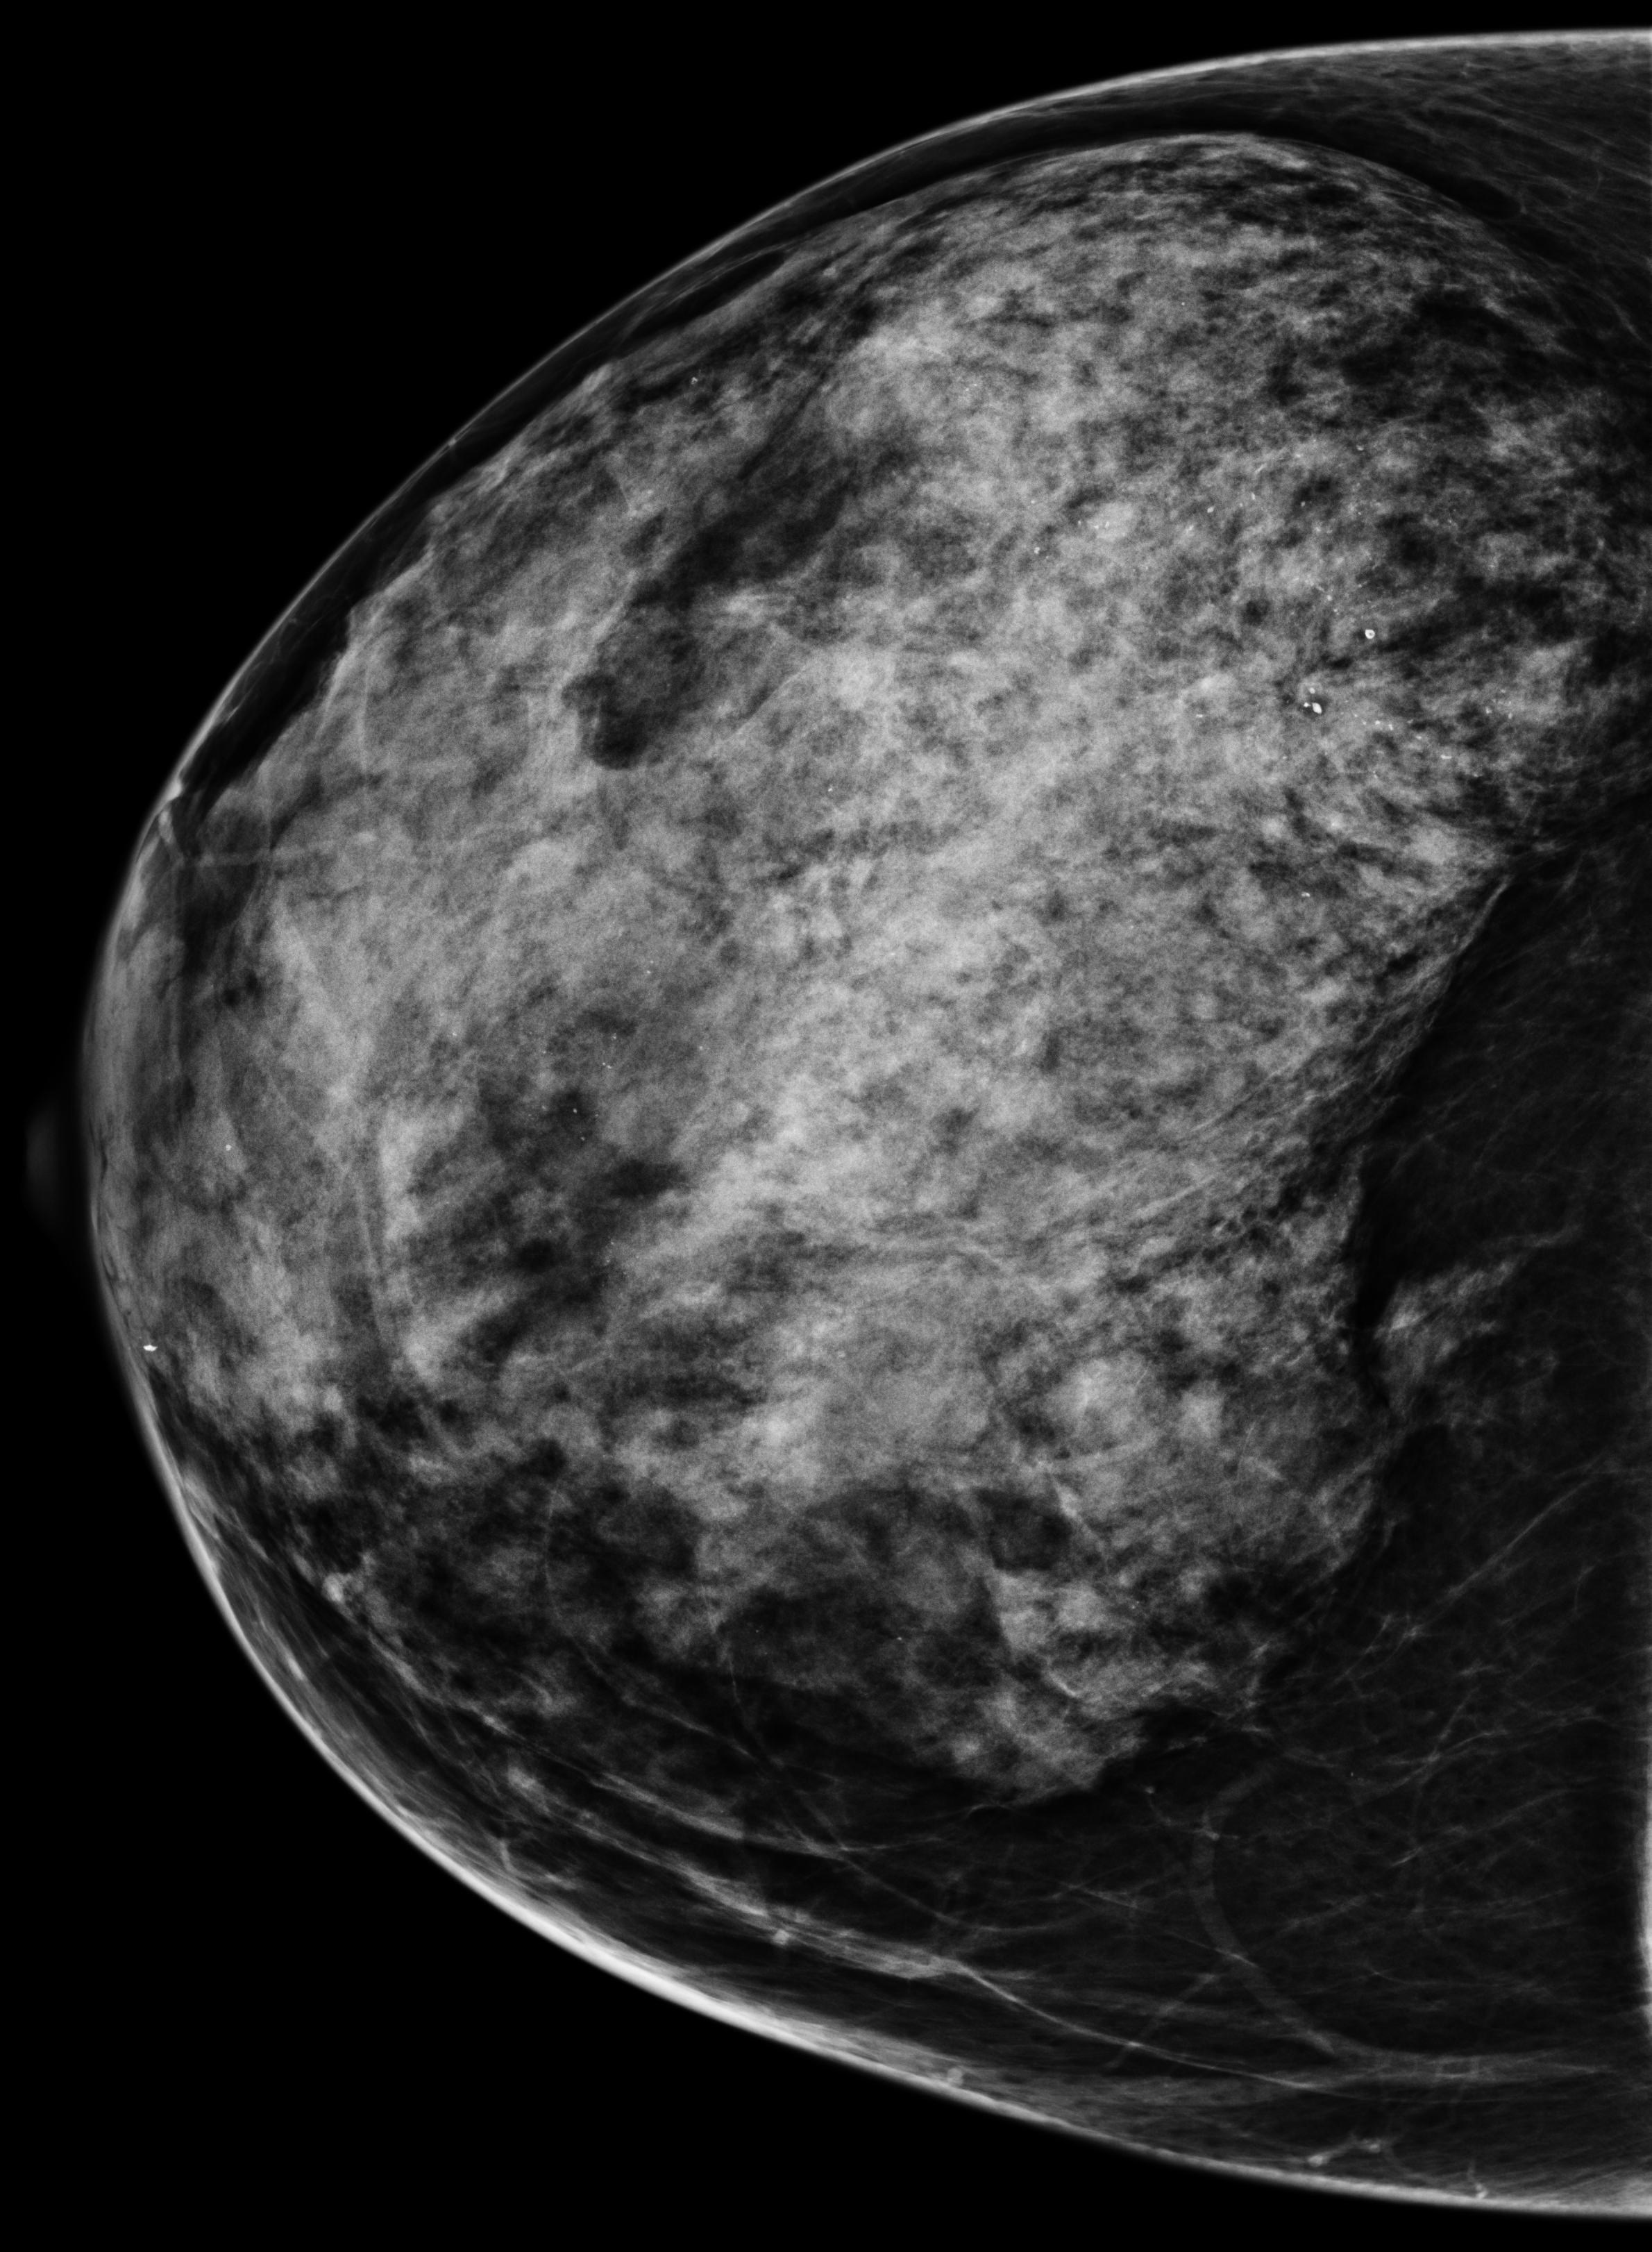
This is the craniocaudal view of the right breast.
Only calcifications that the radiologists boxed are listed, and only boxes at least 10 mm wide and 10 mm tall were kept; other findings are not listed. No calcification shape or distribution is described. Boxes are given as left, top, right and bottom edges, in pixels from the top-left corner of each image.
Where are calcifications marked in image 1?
Calcifications are marked in image 1 (two boxes): {"left": 504, "top": 956, "right": 682, "bottom": 1173} and {"left": 1018, "top": 442, "right": 1565, "bottom": 846}.
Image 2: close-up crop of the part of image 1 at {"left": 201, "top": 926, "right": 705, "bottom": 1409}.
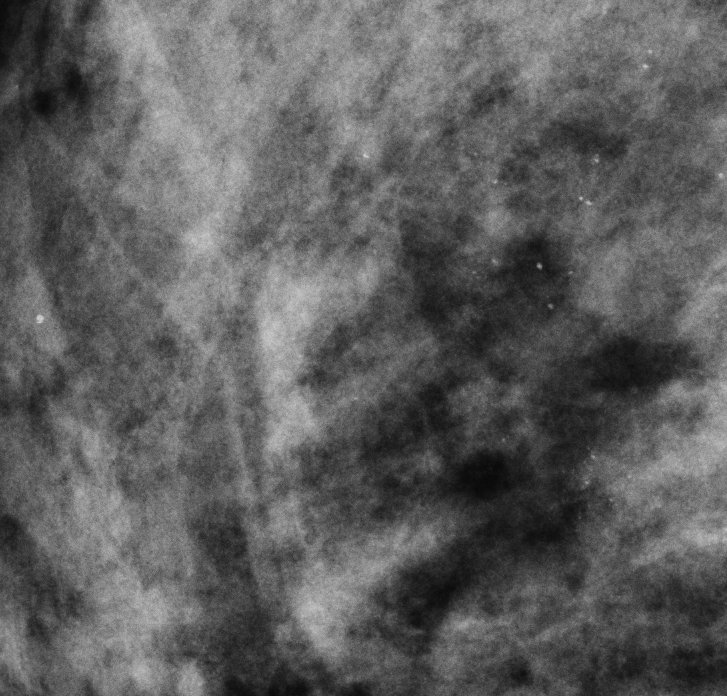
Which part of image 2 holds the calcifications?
Marked in image 2: calcifications, at {"left": 437, "top": 43, "right": 694, "bottom": 355}.
Image 2 contains the first of the boxes listed for image 1.
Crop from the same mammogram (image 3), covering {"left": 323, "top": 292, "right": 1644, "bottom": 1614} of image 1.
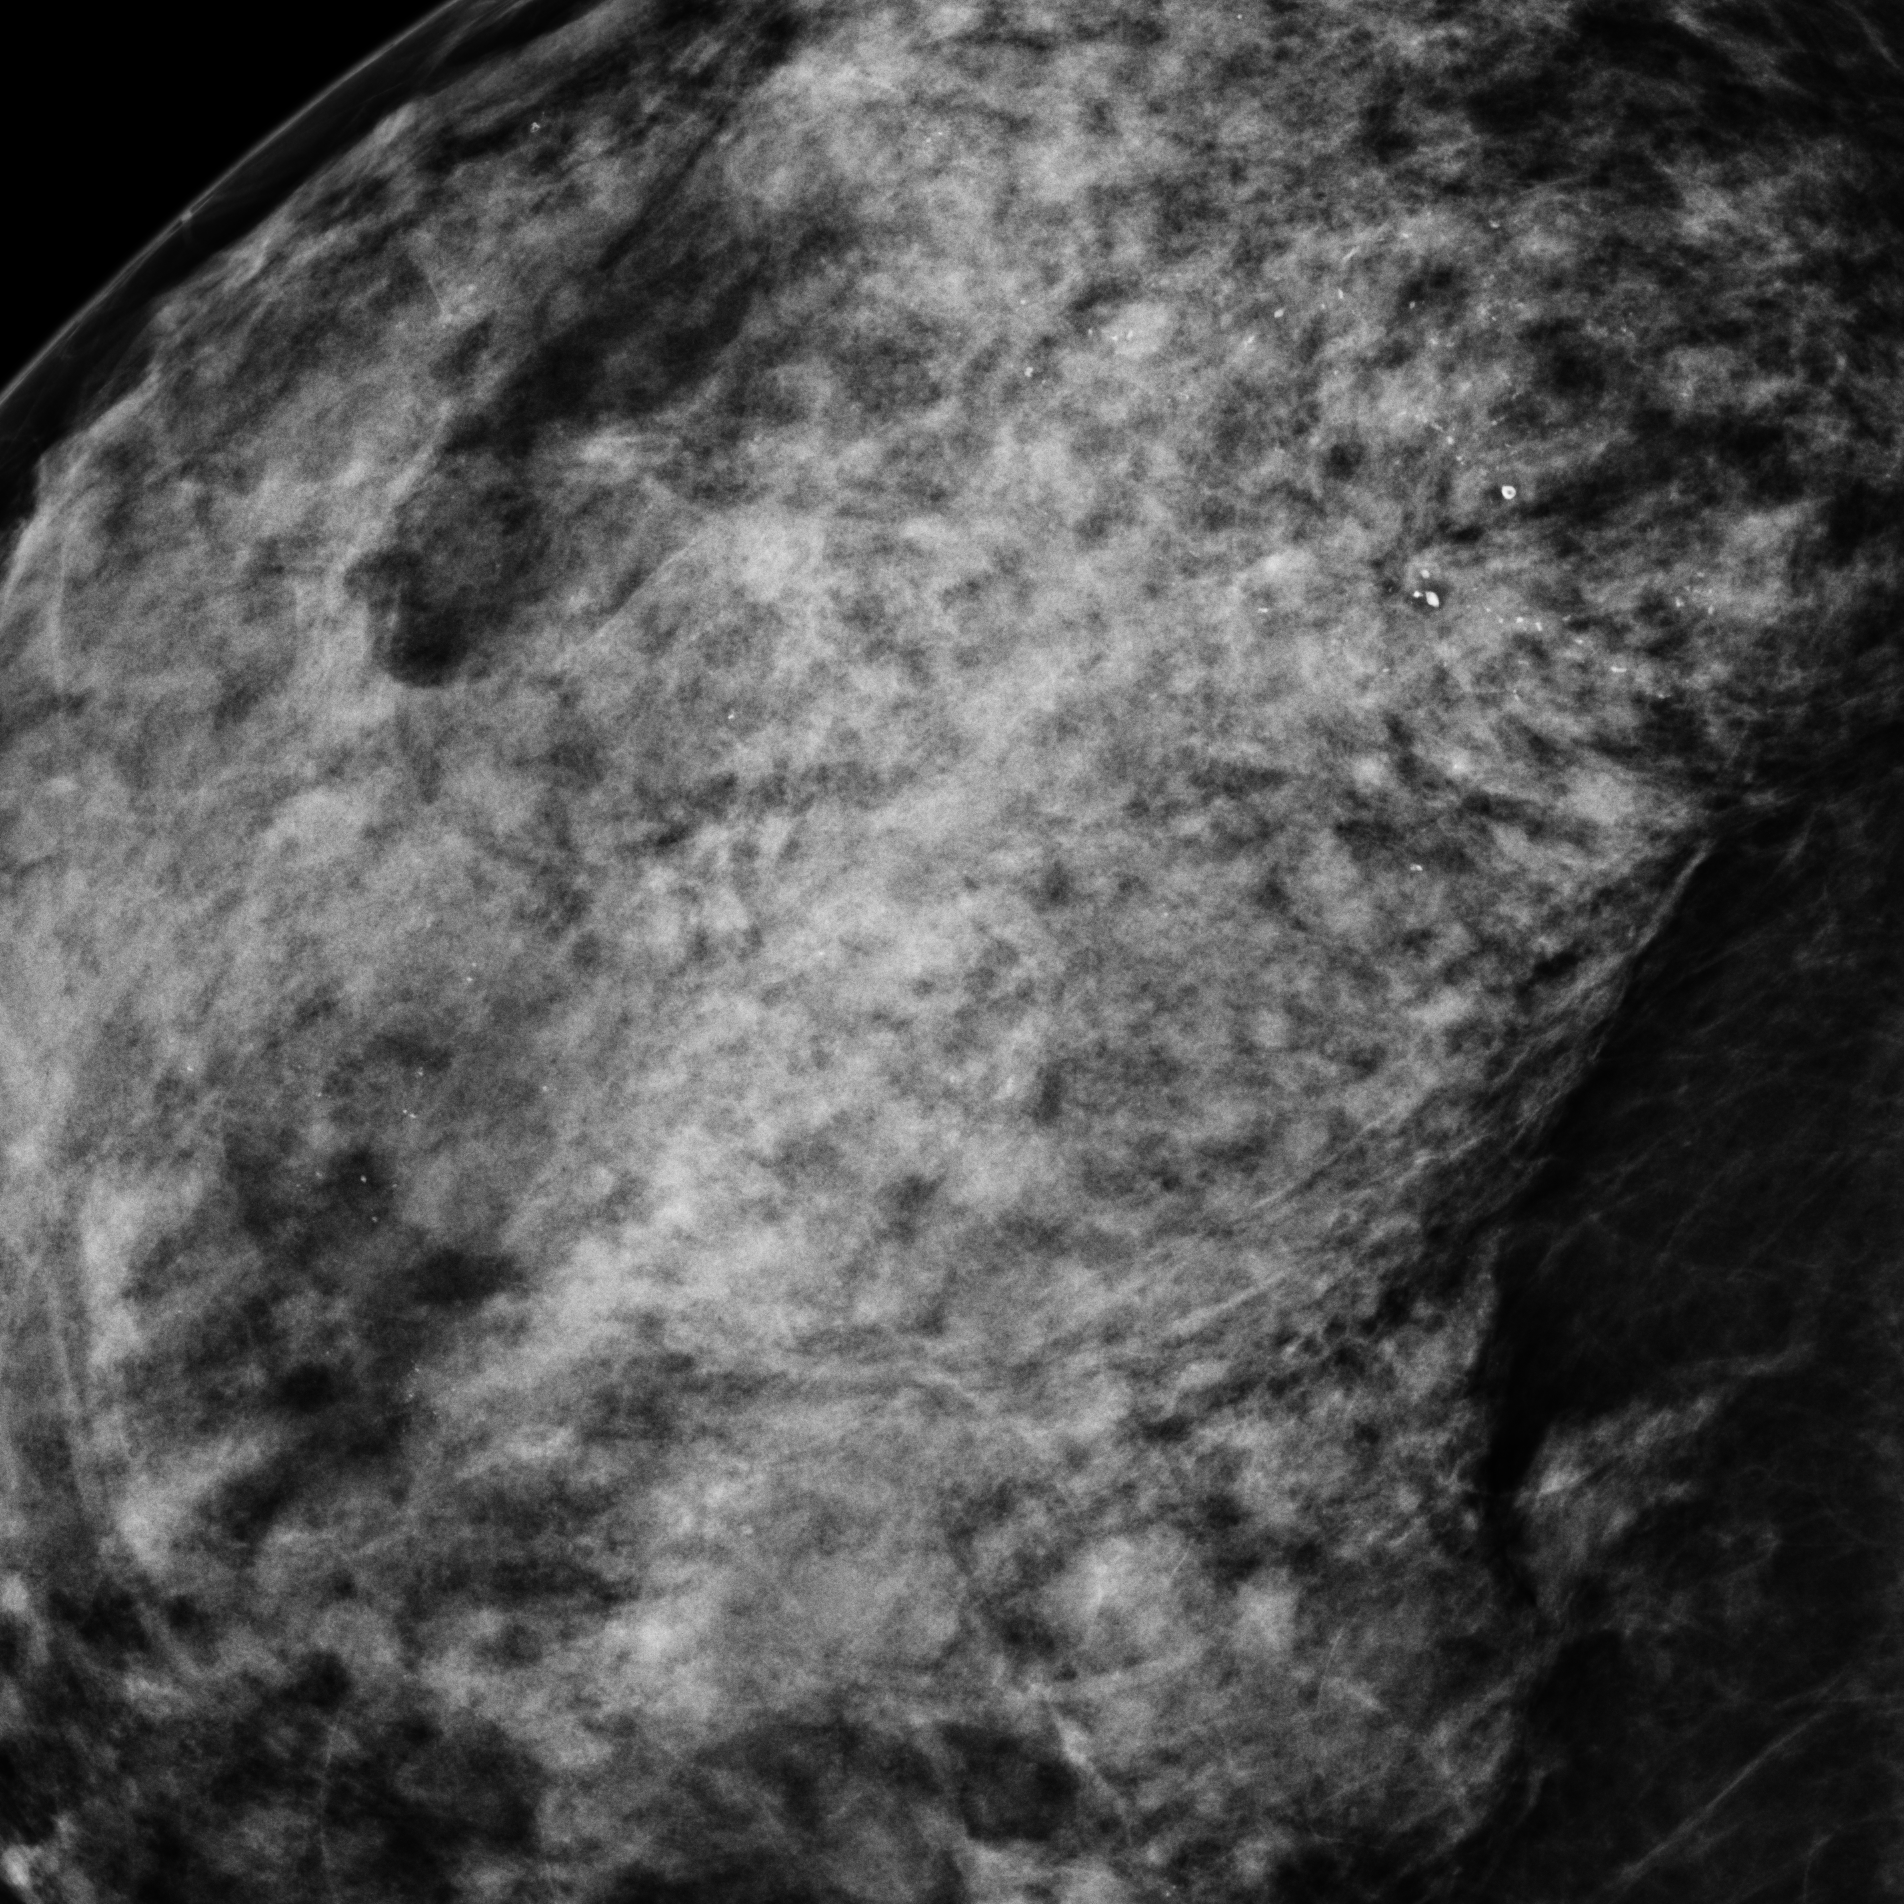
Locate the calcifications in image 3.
The marked calcifications lie within {"left": 261, "top": 956, "right": 518, "bottom": 1268} and {"left": 1001, "top": 216, "right": 1789, "bottom": 798} in image 3.